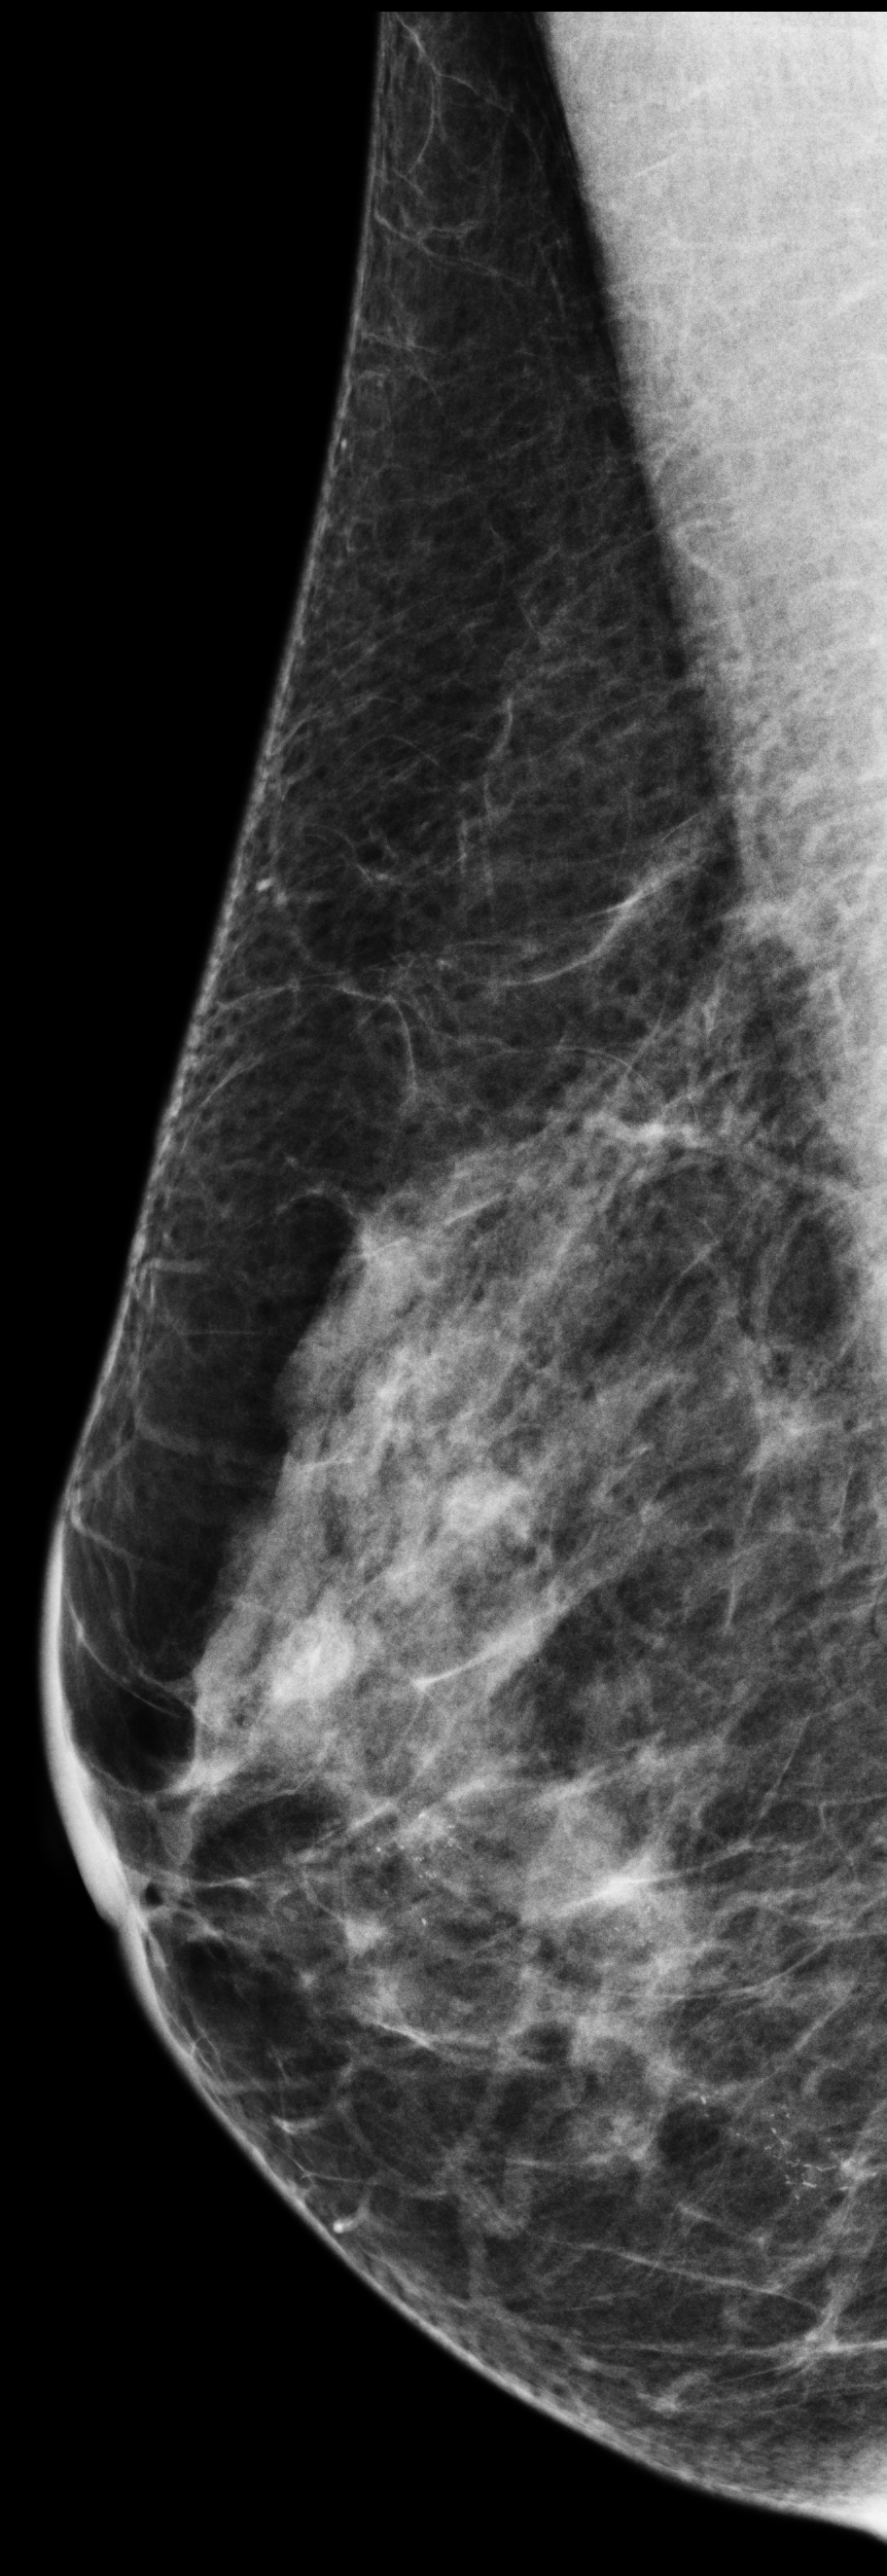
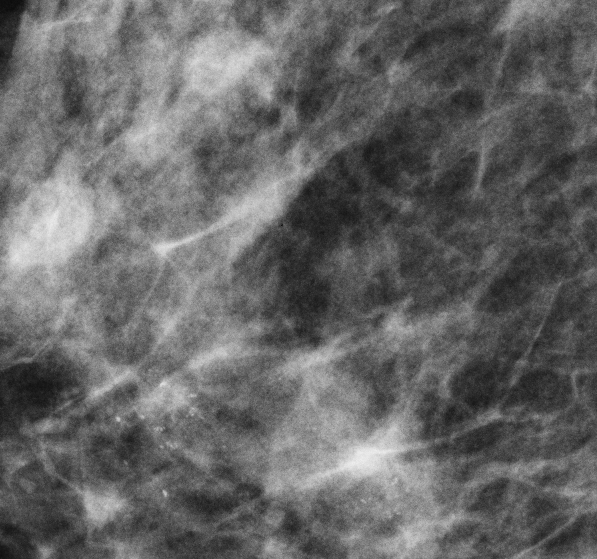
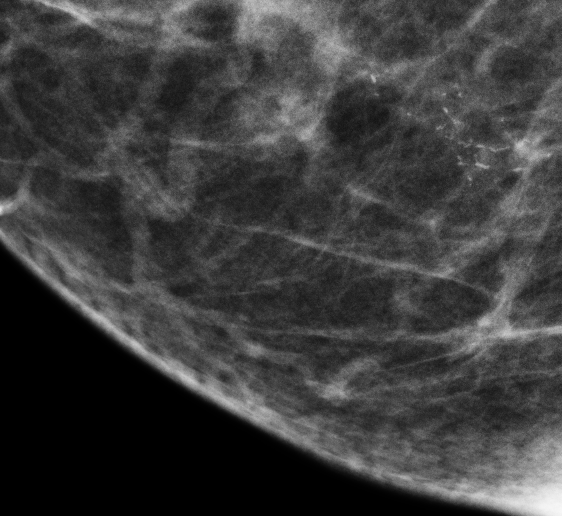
Digital mammography, right breast, mediolateral oblique (MLO) projection.
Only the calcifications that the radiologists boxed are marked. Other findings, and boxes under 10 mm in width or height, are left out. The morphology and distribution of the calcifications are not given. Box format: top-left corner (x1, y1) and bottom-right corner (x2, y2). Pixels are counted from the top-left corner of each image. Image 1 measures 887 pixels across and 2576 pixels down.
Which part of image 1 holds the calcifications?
In image 1, two boxes mark microcalcifications, at {"x1": 347, "y1": 1769, "x2": 685, "y2": 1955} and {"x1": 685, "y1": 2065, "x2": 880, "y2": 2216}.
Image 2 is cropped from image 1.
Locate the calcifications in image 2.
In image 2, the box around the marked calcifications lies at {"x1": 86, "y1": 336, "x2": 433, "y2": 528}.
Image 2 contains the first of the boxes listed for image 1.
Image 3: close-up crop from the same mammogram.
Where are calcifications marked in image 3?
Within this crop (image 3) the box around the marked calcifications lies at {"x1": 354, "y1": 43, "x2": 555, "y2": 198}.
Image 3 contains the second of the boxes listed for image 1.